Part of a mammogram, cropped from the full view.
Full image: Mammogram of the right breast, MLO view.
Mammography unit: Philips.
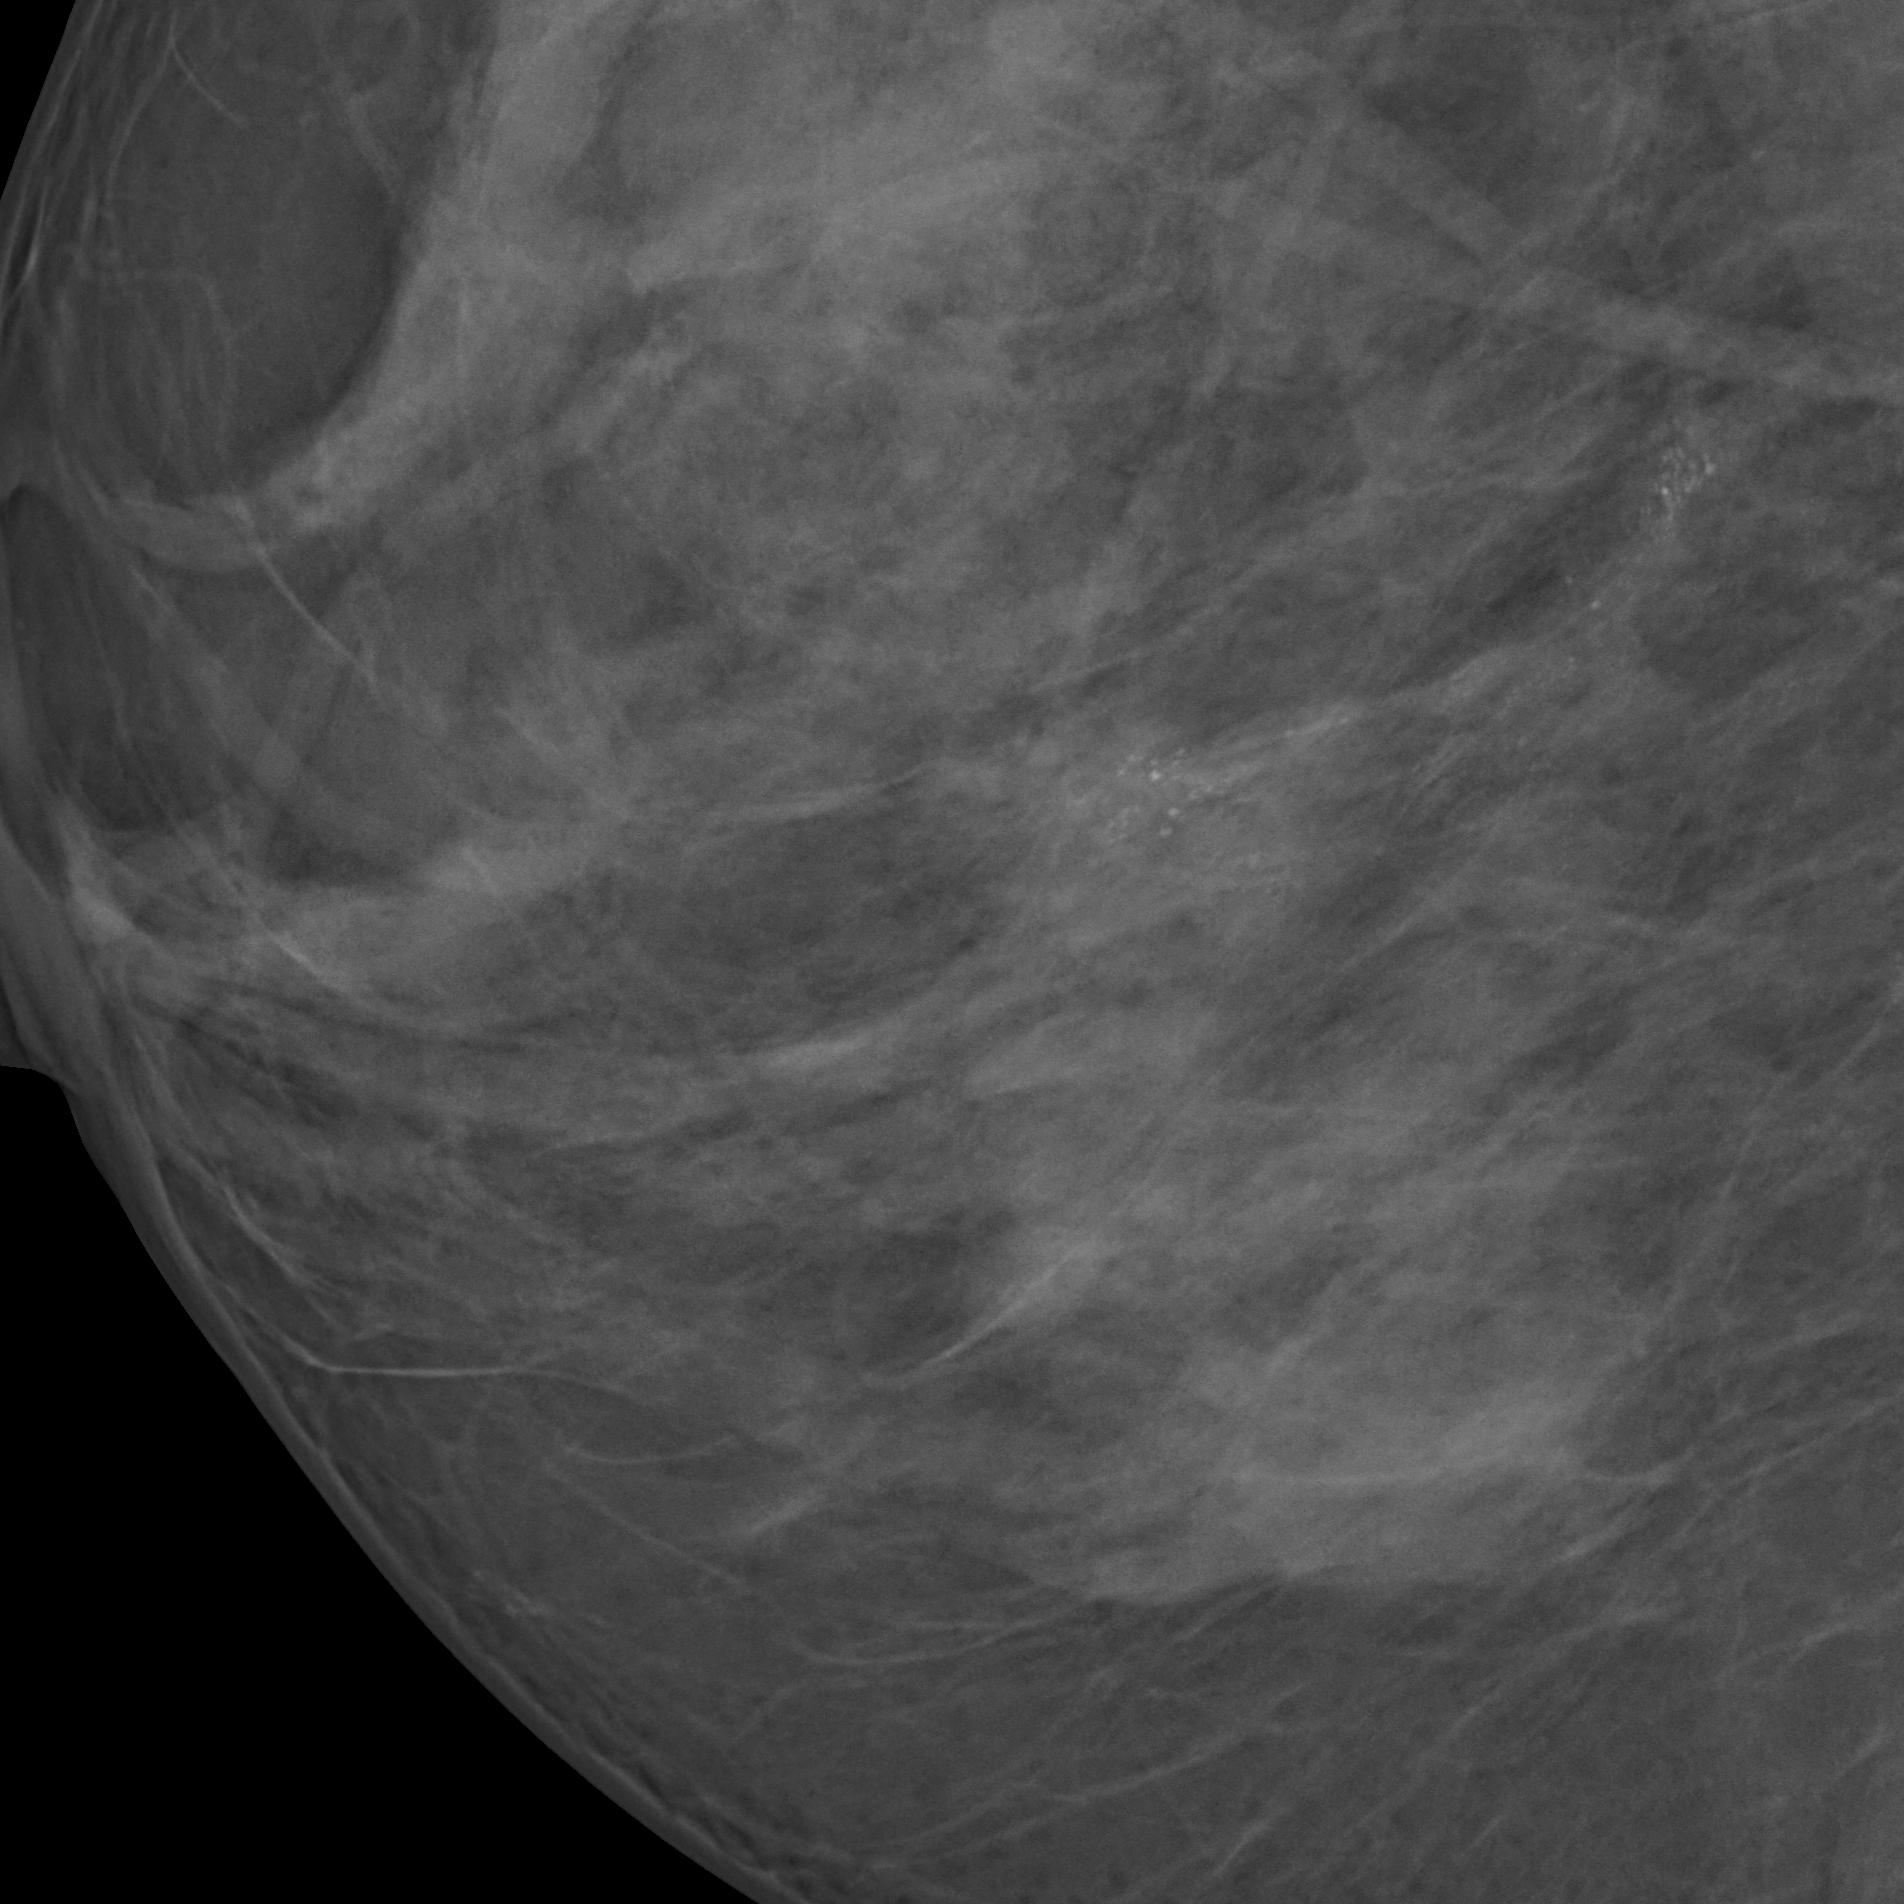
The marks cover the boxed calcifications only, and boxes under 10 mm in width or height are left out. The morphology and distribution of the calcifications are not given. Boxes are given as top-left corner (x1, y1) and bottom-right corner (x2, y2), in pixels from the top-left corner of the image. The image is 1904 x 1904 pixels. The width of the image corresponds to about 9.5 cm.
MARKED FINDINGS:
Calcifications are marked (one box): {"x1": 901, "y1": 383, "x2": 1779, "y2": 930}.
Size of the box: about 44 x 27 mm (width x height).